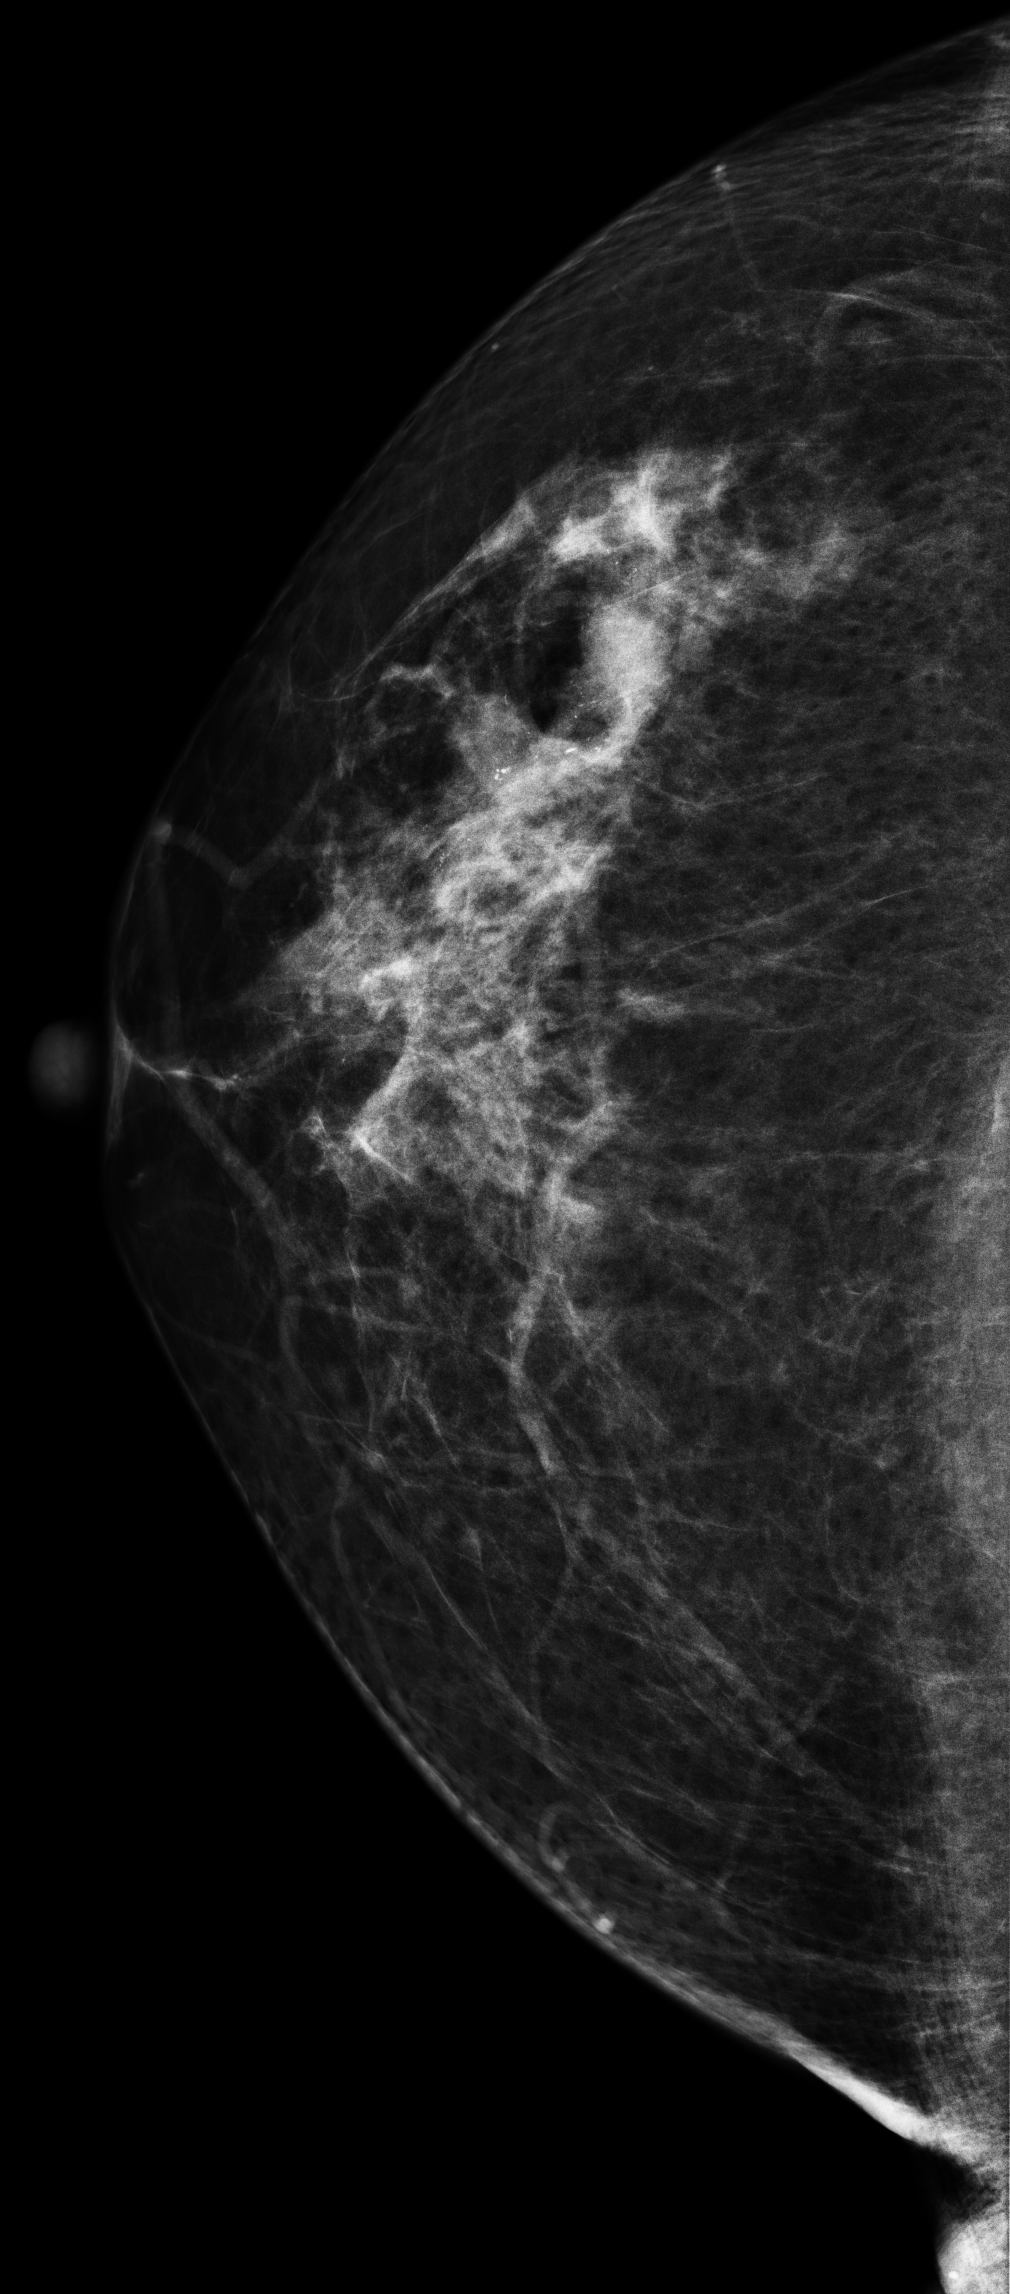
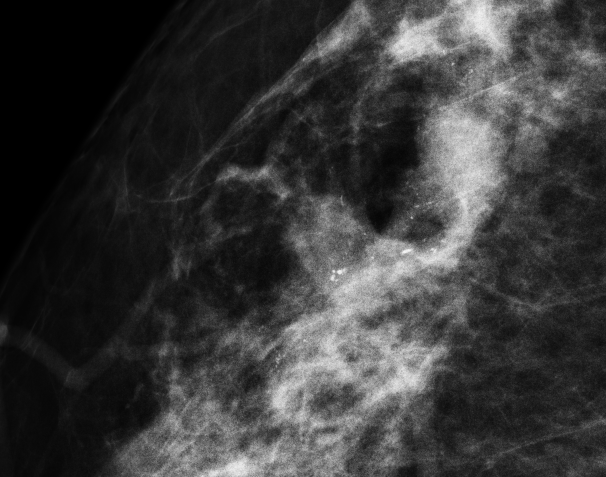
Mammogram of the right breast, craniocaudal (CC) view.
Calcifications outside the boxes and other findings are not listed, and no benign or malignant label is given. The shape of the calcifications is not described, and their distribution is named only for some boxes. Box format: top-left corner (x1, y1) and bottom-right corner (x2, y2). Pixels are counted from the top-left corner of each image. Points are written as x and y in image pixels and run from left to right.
In image 1, one box marks microcalcifications, at {"x1": 479, "y1": 538, "x2": 691, "y2": 800}.
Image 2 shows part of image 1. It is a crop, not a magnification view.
In image 2, one box marks microcalcifications, at {"x1": 315, "y1": 39, "x2": 527, "y2": 301}.
17 individual microcalcifications are marked in image 2: {"x": 332, "y": 278}, {"x": 333, "y": 271}, {"x": 340, "y": 271}, {"x": 342, "y": 203}, {"x": 364, "y": 234}, {"x": 372, "y": 257}, {"x": 405, "y": 251}, {"x": 411, "y": 217}, {"x": 417, "y": 194}, {"x": 417, "y": 206}, {"x": 424, "y": 240}, {"x": 429, "y": 202}, {"x": 434, "y": 250}, {"x": 443, "y": 51}, {"x": 443, "y": 241}, {"x": 452, "y": 64}, {"x": 471, "y": 70}.